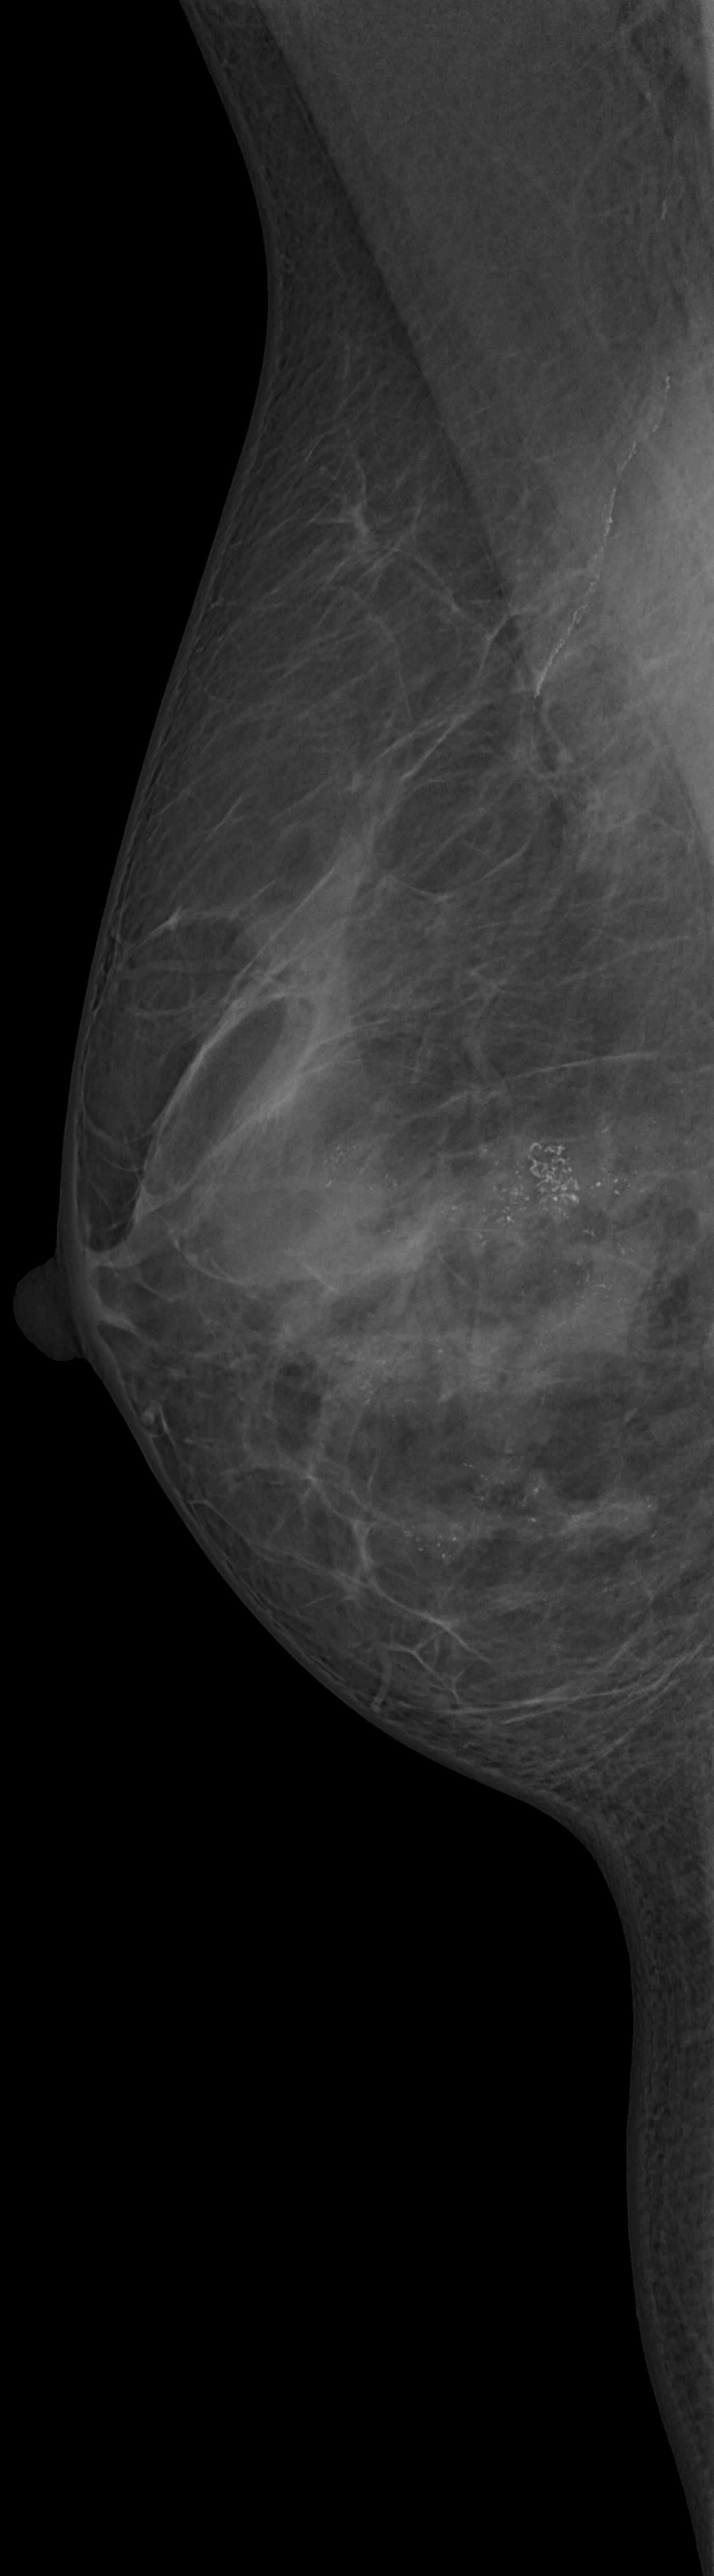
This is the mediolateral oblique view of the right breast.
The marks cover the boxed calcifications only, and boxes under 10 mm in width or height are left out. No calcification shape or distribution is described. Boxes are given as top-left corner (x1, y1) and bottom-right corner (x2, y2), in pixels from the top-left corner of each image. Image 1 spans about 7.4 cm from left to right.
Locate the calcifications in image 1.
Microcalcifications are marked in image 1 (one box): (x1=116, y1=1110, x2=673, y2=1601).
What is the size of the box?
Size of the box: about 58 x 51 mm (width x height).
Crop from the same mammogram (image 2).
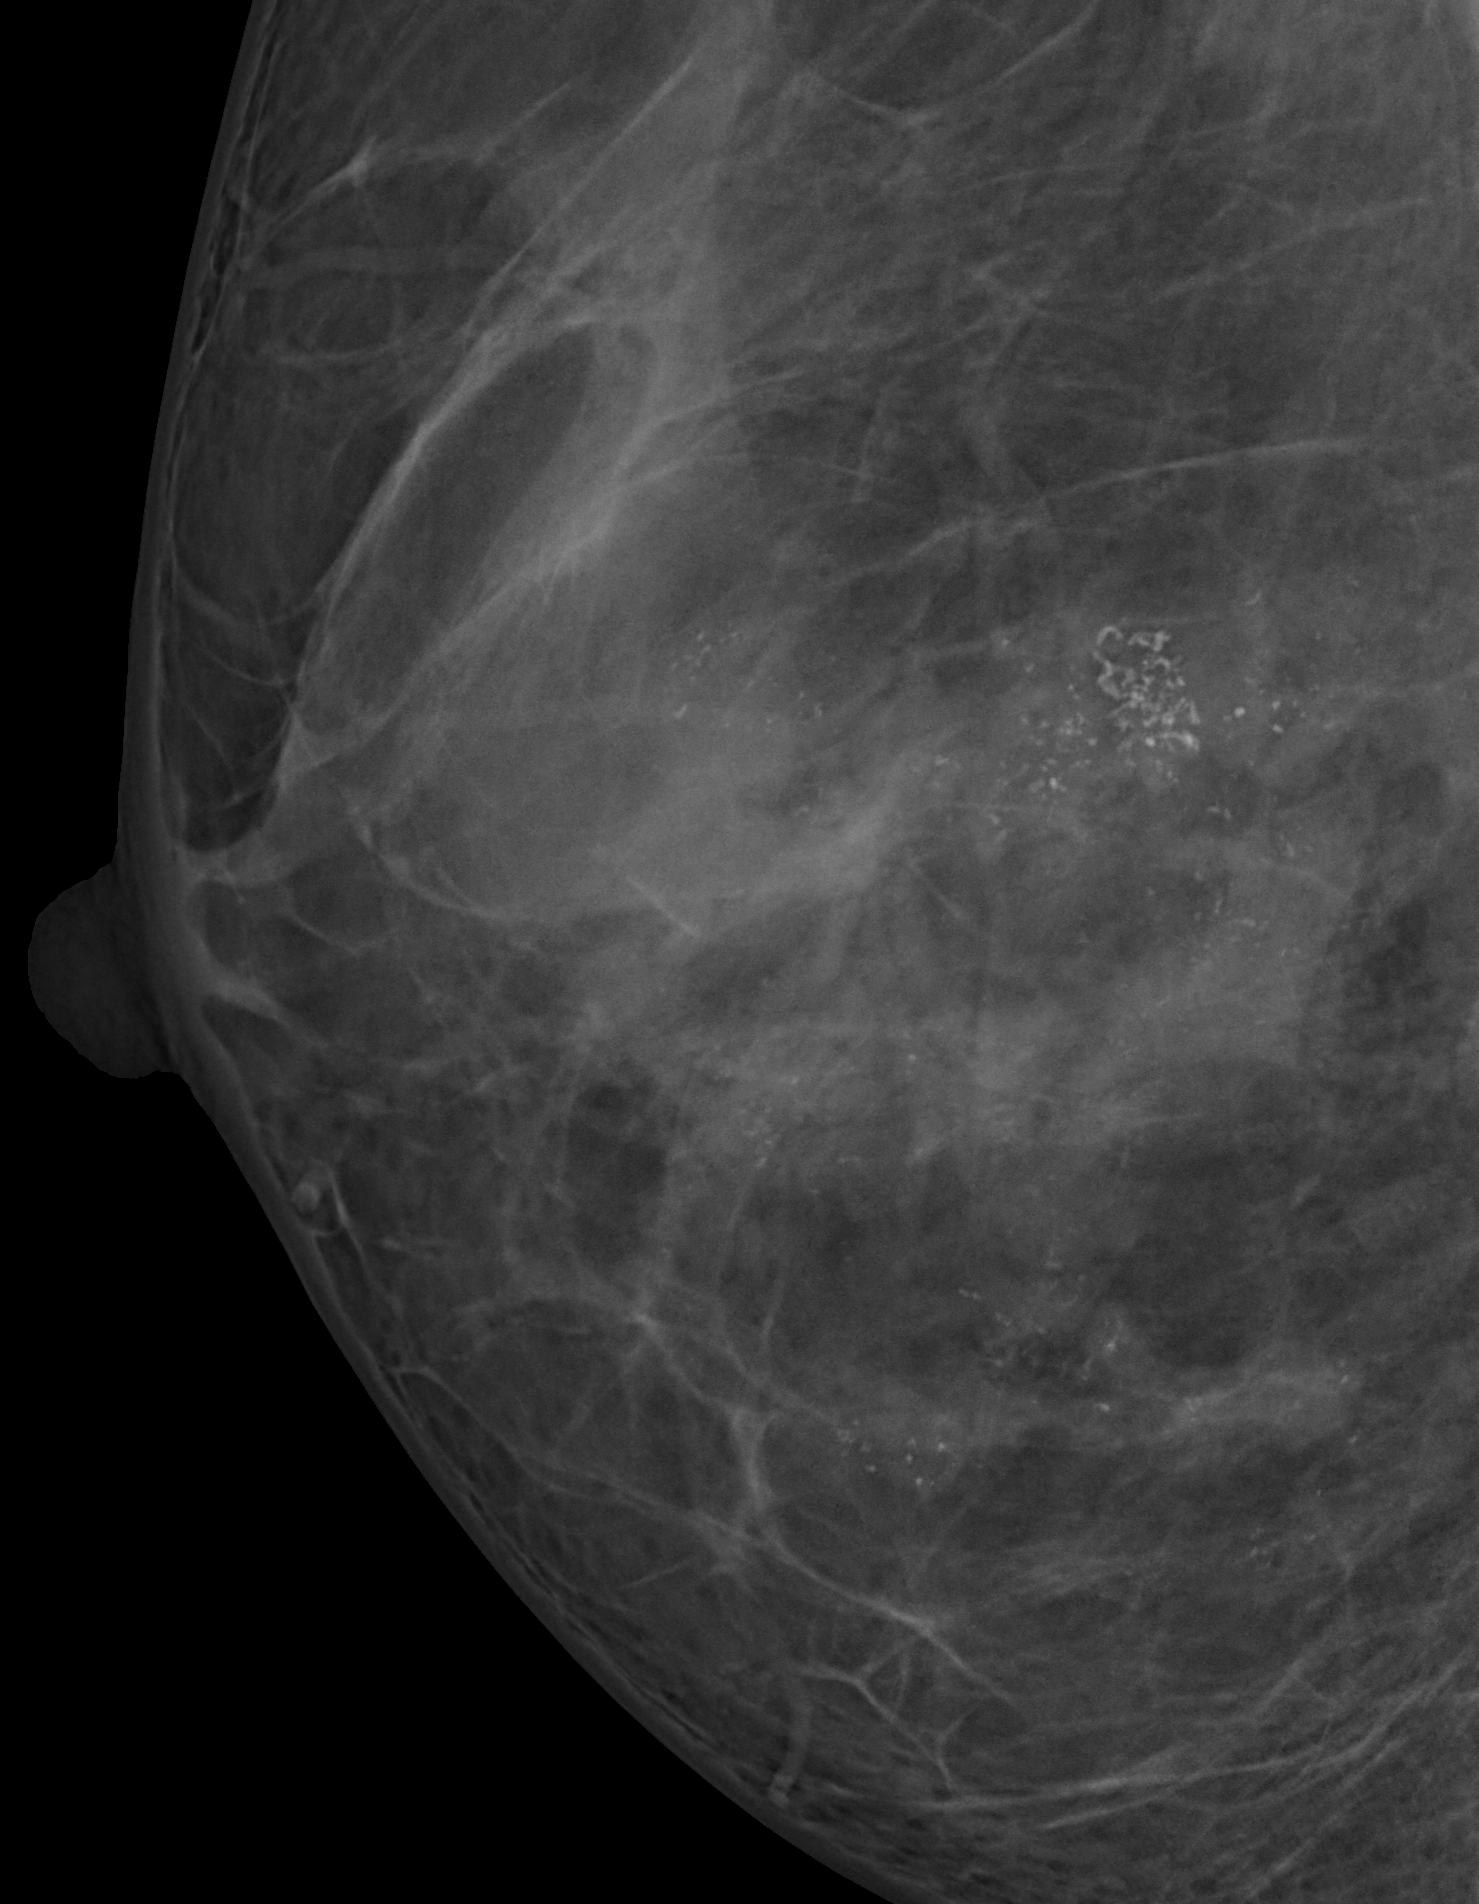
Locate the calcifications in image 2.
In image 2, the box around the marked calcifications lies at (x1=241, y1=558, x2=1395, y2=1576).